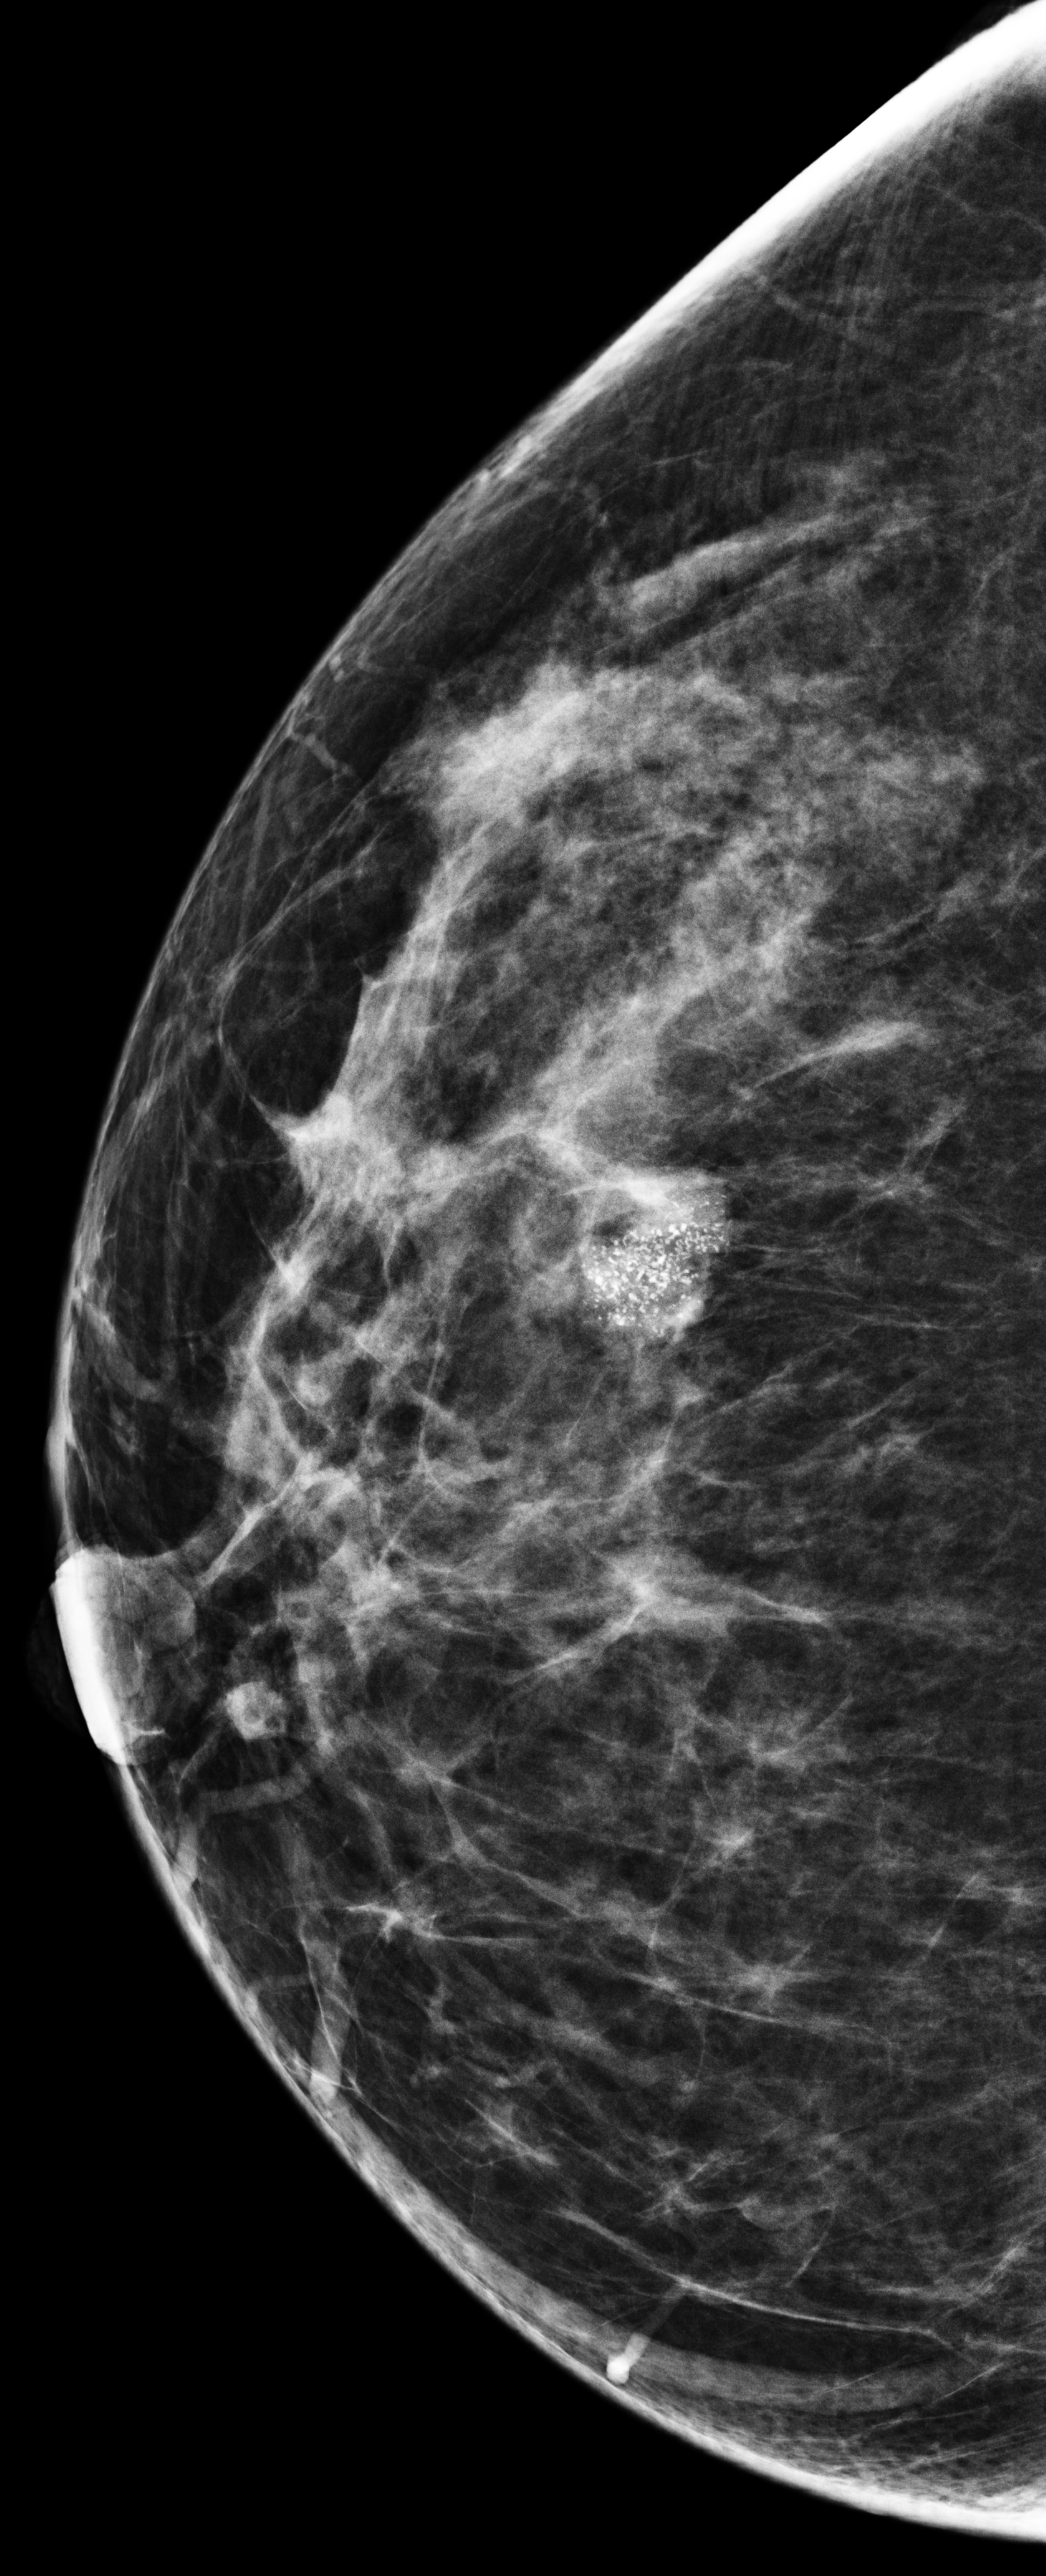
Craniocaudal (CC) view, right breast, digital mammogram.
Mammography unit: Hologic.
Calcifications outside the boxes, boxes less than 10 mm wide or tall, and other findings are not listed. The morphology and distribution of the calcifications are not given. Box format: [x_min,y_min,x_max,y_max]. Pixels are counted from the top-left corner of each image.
Marked calcifications in image 1: [545,1153,764,1367]
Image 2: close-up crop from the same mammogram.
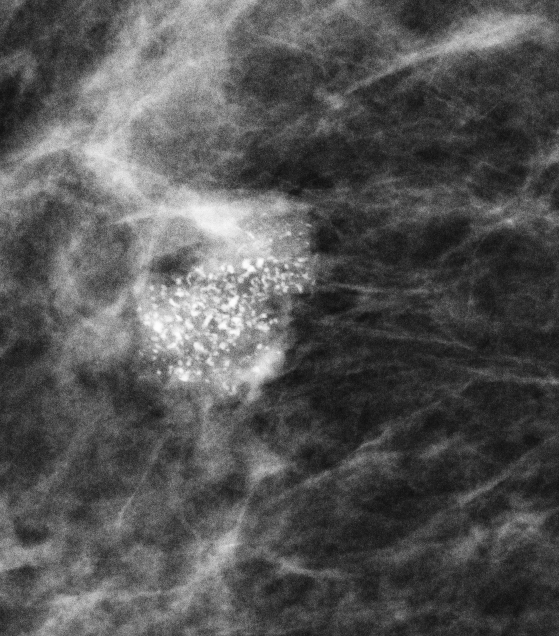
Marked calcifications in image 2: [93,173,357,431]